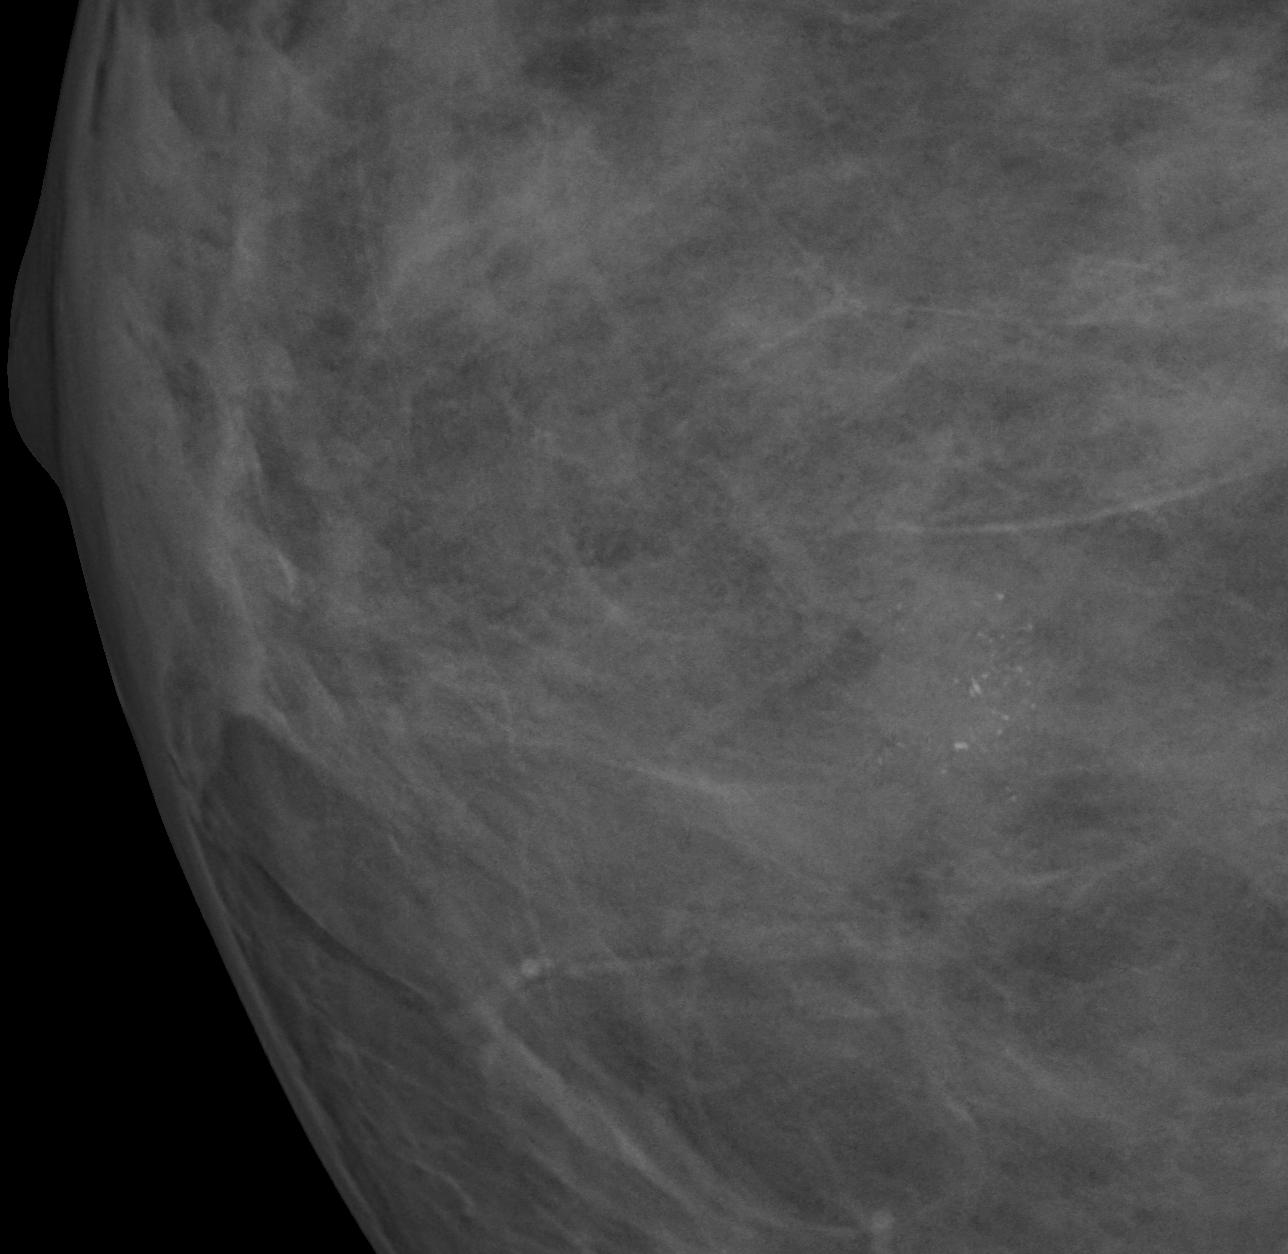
Close-up crop from a mammogram.
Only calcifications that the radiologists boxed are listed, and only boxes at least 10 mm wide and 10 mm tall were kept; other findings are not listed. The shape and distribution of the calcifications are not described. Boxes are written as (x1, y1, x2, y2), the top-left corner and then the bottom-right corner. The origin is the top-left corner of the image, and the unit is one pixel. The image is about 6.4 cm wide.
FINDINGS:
Calcifications are marked (one box): (867, 554, 1083, 861).
The box measures about 11 x 15 mm (width x height).